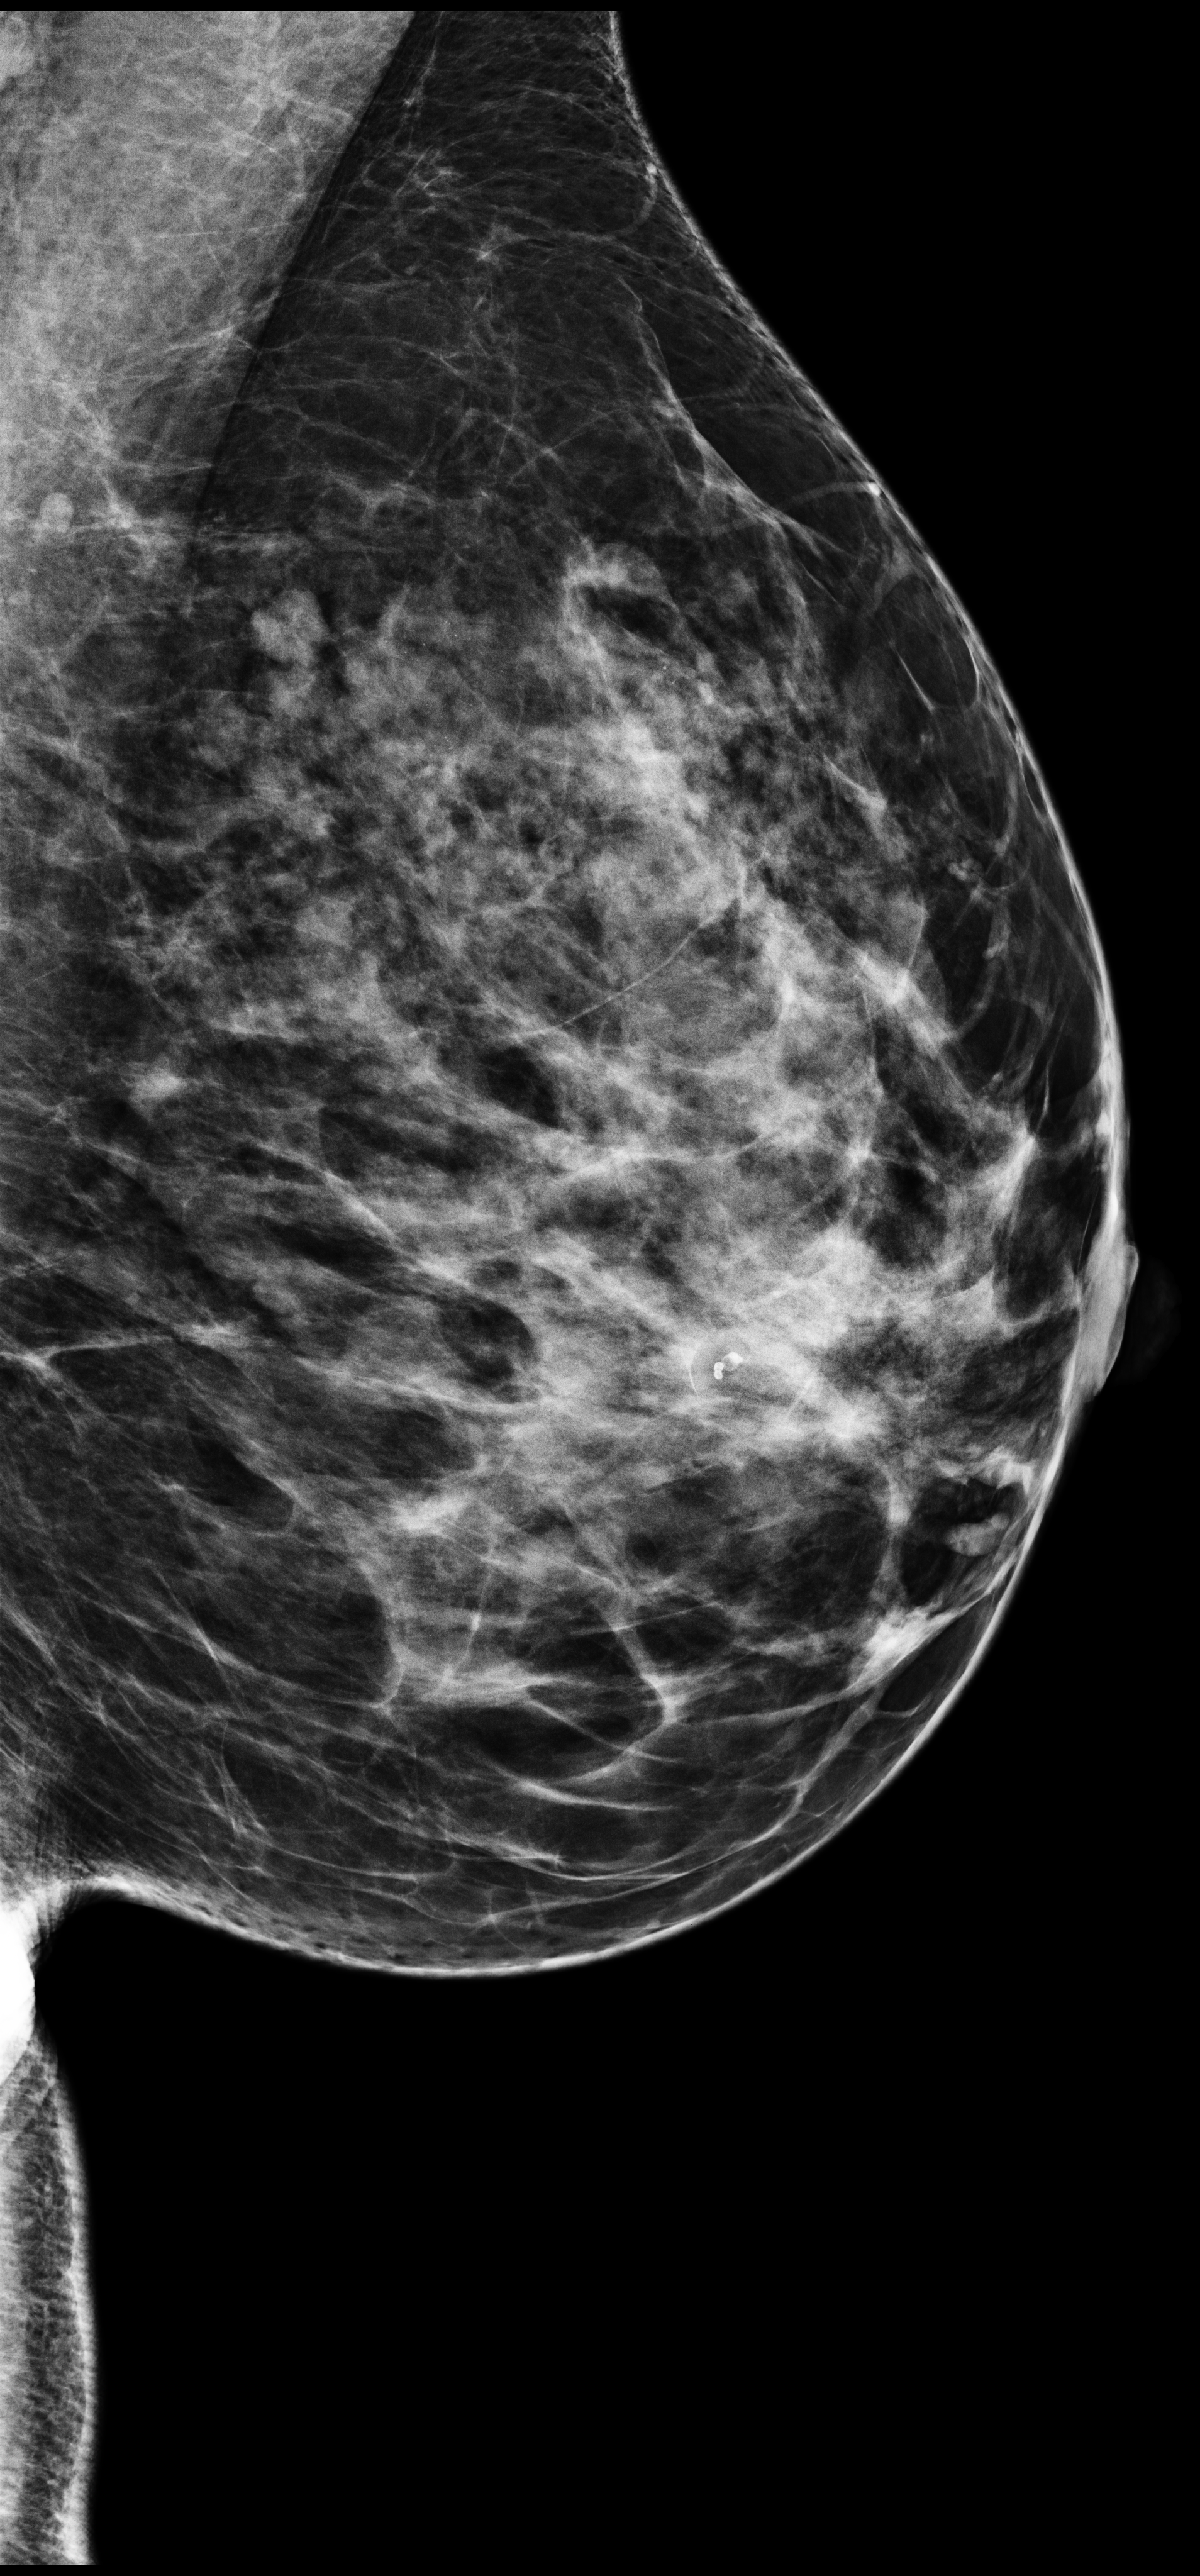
Digital mammography, left breast, mediolateral oblique (MLO) projection.
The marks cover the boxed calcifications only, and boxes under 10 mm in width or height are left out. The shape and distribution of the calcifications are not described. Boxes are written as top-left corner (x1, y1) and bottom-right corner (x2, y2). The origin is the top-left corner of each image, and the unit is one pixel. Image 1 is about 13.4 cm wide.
In image 1, one box marks calcifications, at {"x1": 364, "y1": 606, "x2": 525, "y2": 718}.
The box measures about 18 x 12 mm (width x height).
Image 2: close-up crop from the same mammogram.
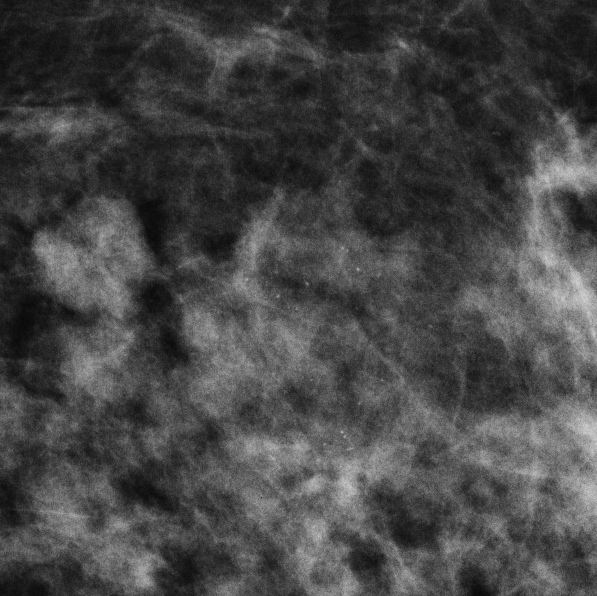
Marked in image 2: calcifications, at {"x1": 212, "y1": 222, "x2": 468, "y2": 400}.